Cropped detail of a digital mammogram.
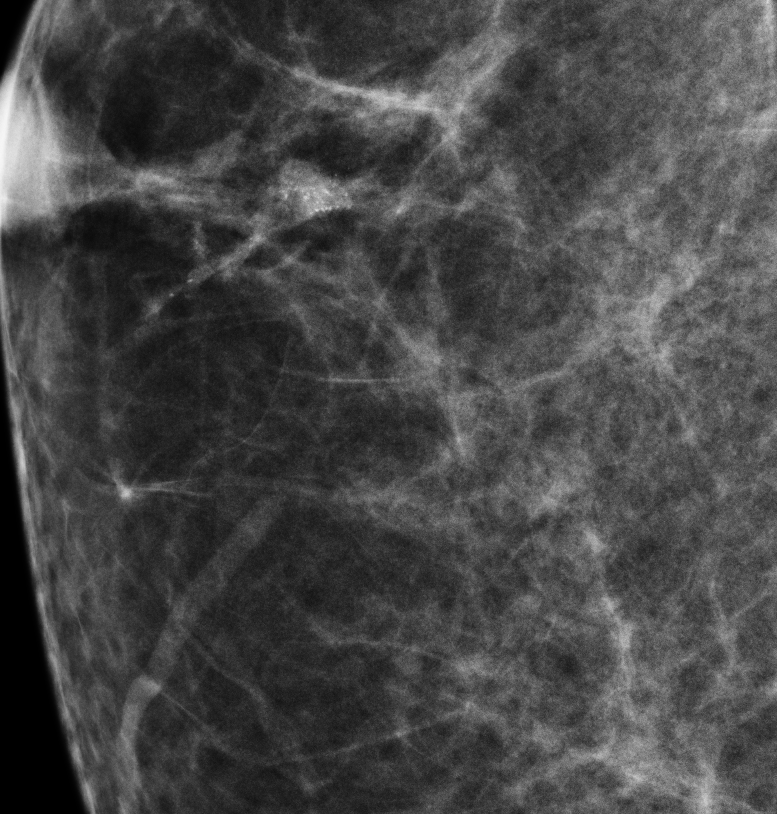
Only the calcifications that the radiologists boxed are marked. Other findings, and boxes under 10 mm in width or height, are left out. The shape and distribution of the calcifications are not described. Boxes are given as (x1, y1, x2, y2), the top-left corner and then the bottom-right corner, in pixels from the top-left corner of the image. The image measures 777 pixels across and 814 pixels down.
Calcifications are marked (one box): (184, 108, 393, 271).